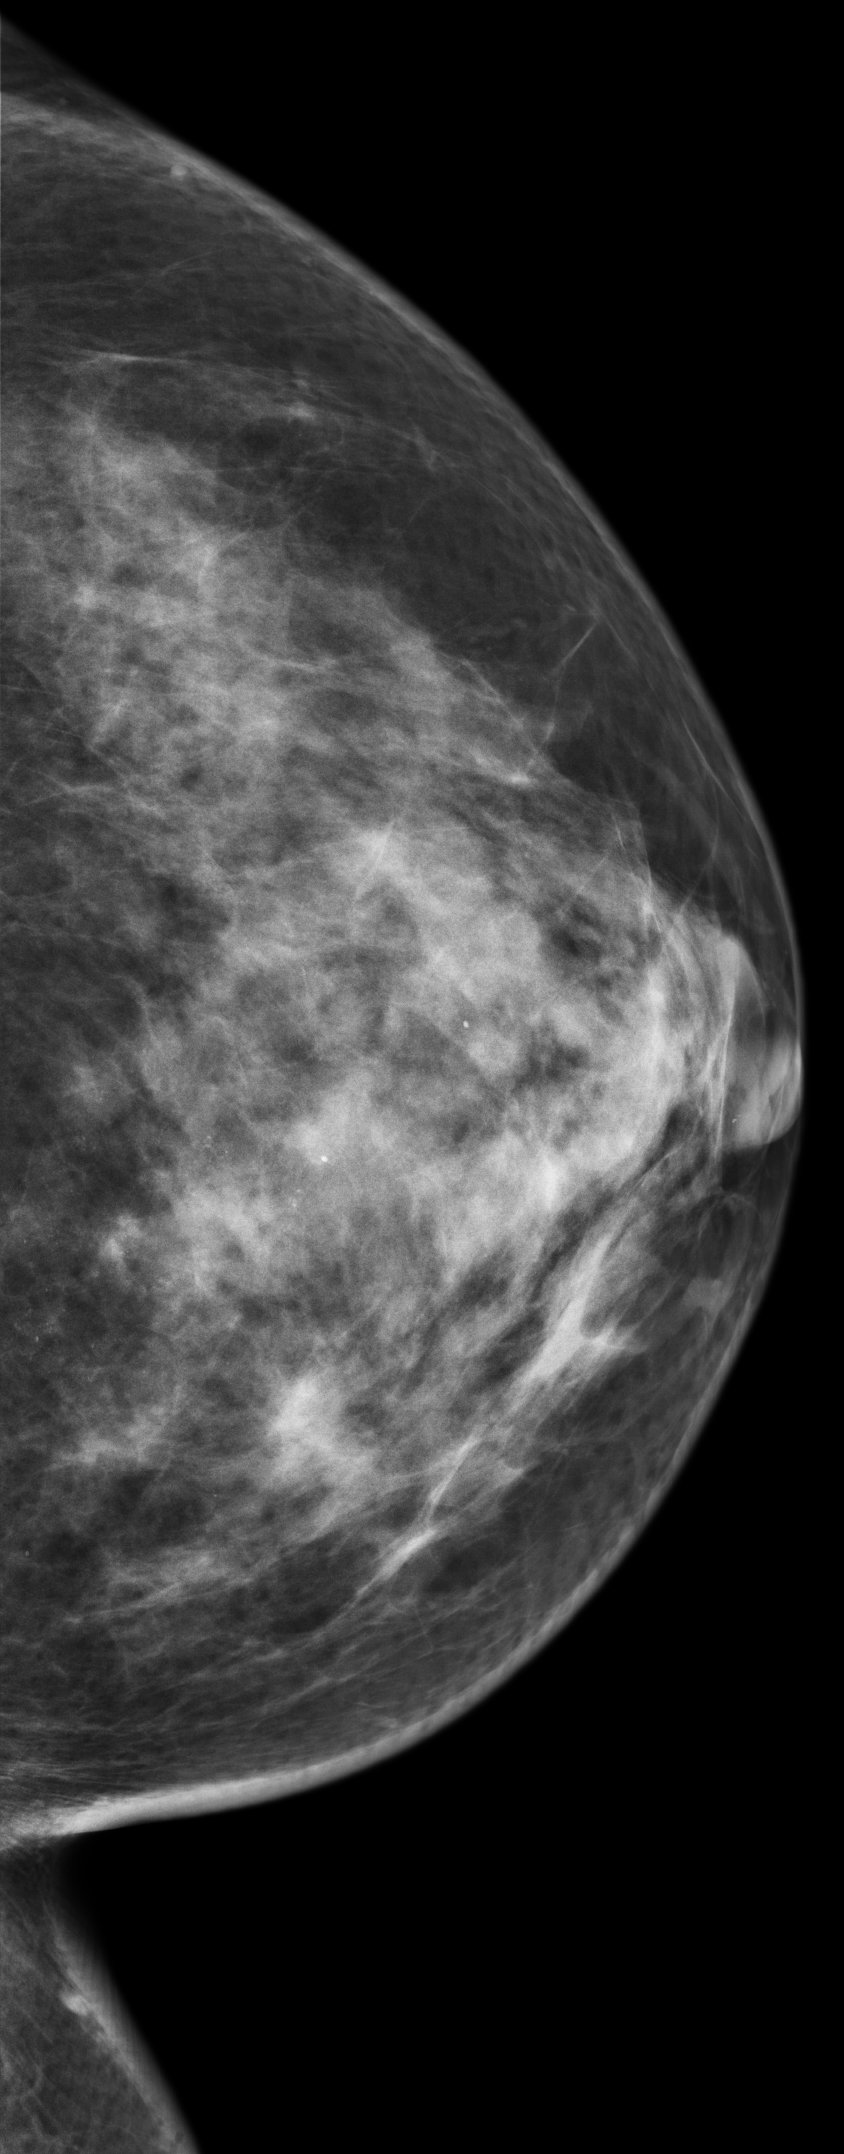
Digital mammography, left breast, craniocaudal projection.
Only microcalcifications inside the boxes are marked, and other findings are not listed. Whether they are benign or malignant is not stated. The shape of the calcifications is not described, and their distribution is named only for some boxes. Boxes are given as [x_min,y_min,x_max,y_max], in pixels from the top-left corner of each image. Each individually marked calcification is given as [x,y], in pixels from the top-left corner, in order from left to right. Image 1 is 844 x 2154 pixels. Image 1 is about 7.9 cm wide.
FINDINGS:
Marked in image 1: microcalcifications, at [2,1103,350,1576].
The box measures about 33 x 45 mm (width x height).
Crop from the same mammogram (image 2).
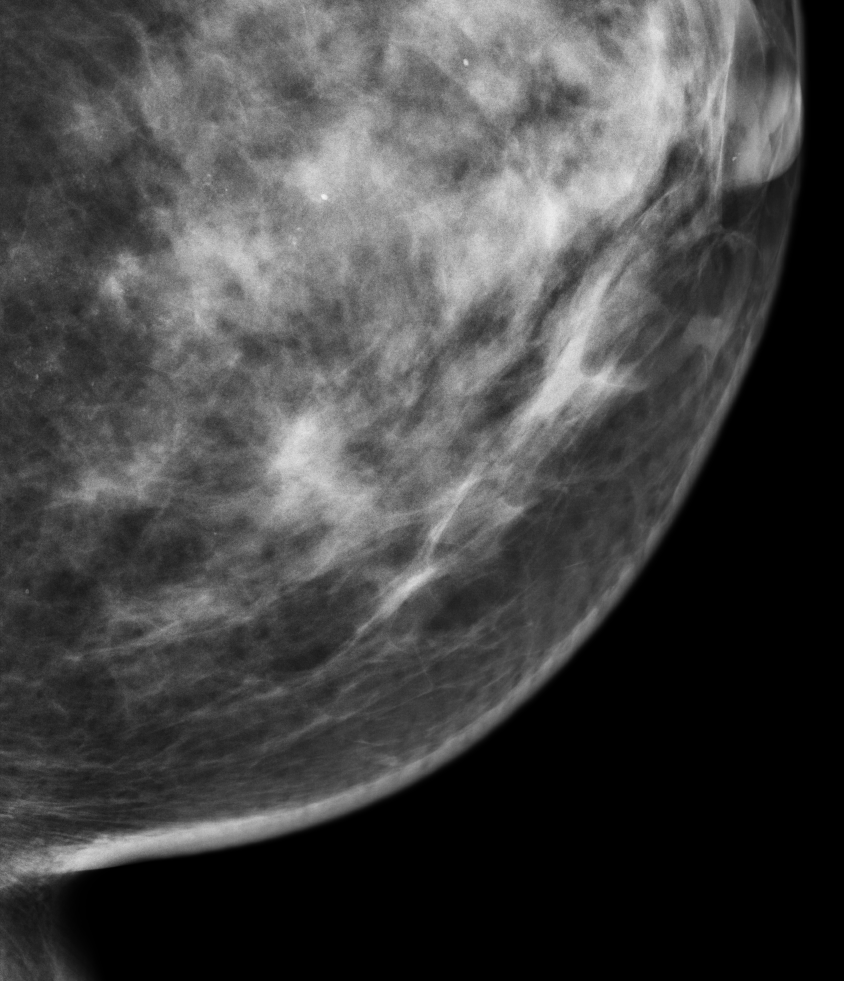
Microcalcifications are marked in image 2 (one box): [2,141,350,614].
Individual microcalcifications marked in image 2 (20): [19,366], [25,279], [27,591], [29,349], [37,376], [46,327], [47,361], [49,369], [63,348], [71,228], [83,176], [92,384], [94,185], [144,410], [208,175], [215,533], [226,189], [294,243], [298,228], [323,196].